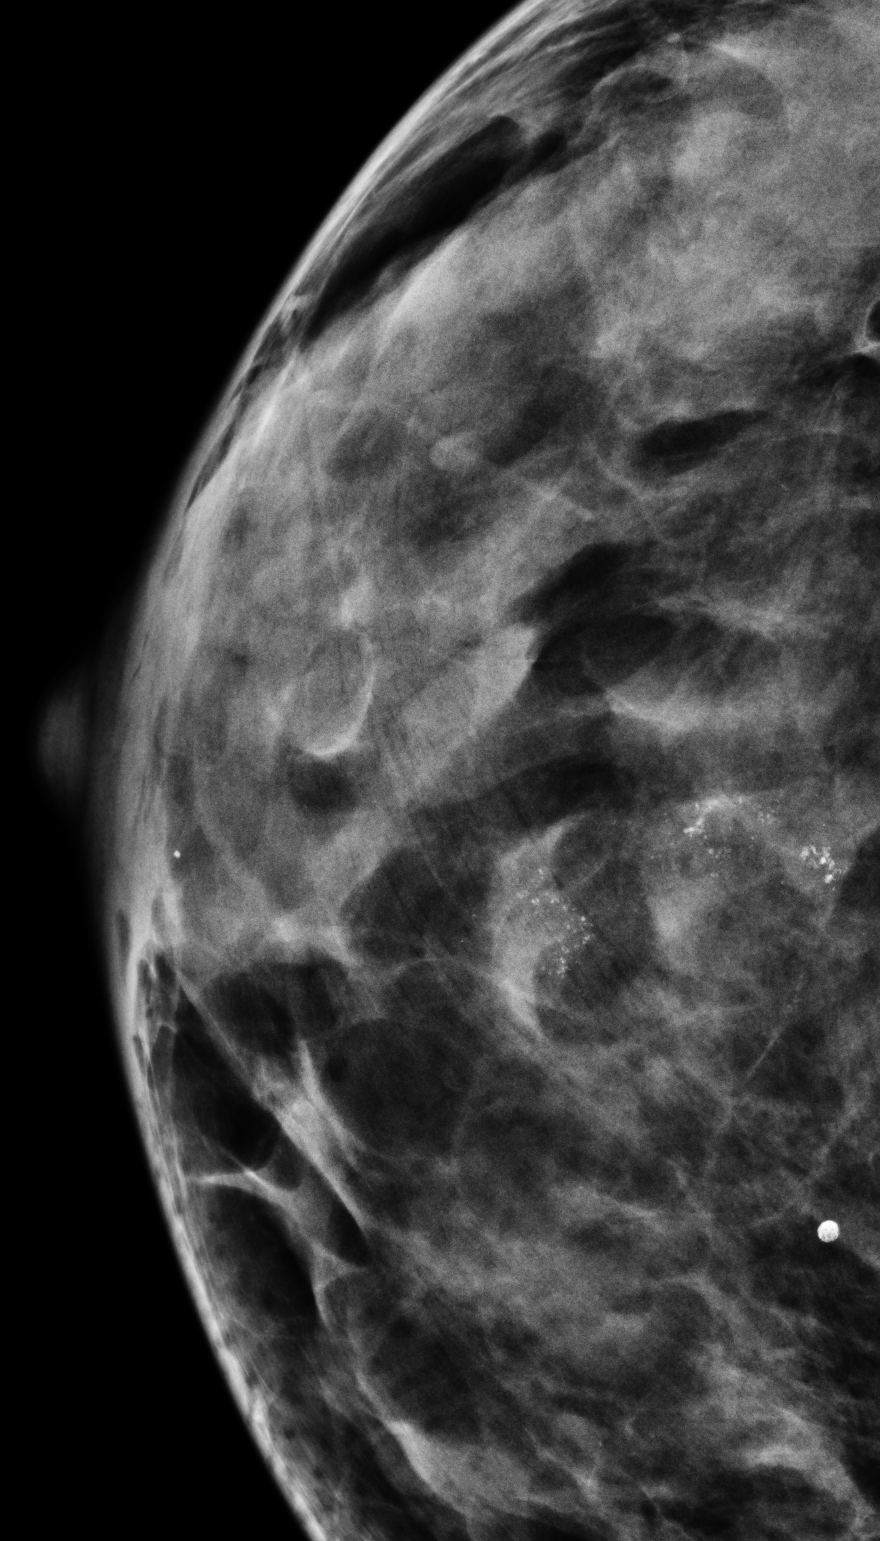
This image is cropped from a mammogram.
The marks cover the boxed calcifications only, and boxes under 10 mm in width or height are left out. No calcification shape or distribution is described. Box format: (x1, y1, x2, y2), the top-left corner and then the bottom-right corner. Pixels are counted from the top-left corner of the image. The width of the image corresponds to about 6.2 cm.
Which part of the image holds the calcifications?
In the image, two boxes mark calcifications, at (471, 805, 624, 1023) and (658, 769, 852, 922).
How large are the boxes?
The boxes measure about 11 x 15 mm and 14 x 11 mm (width x height).